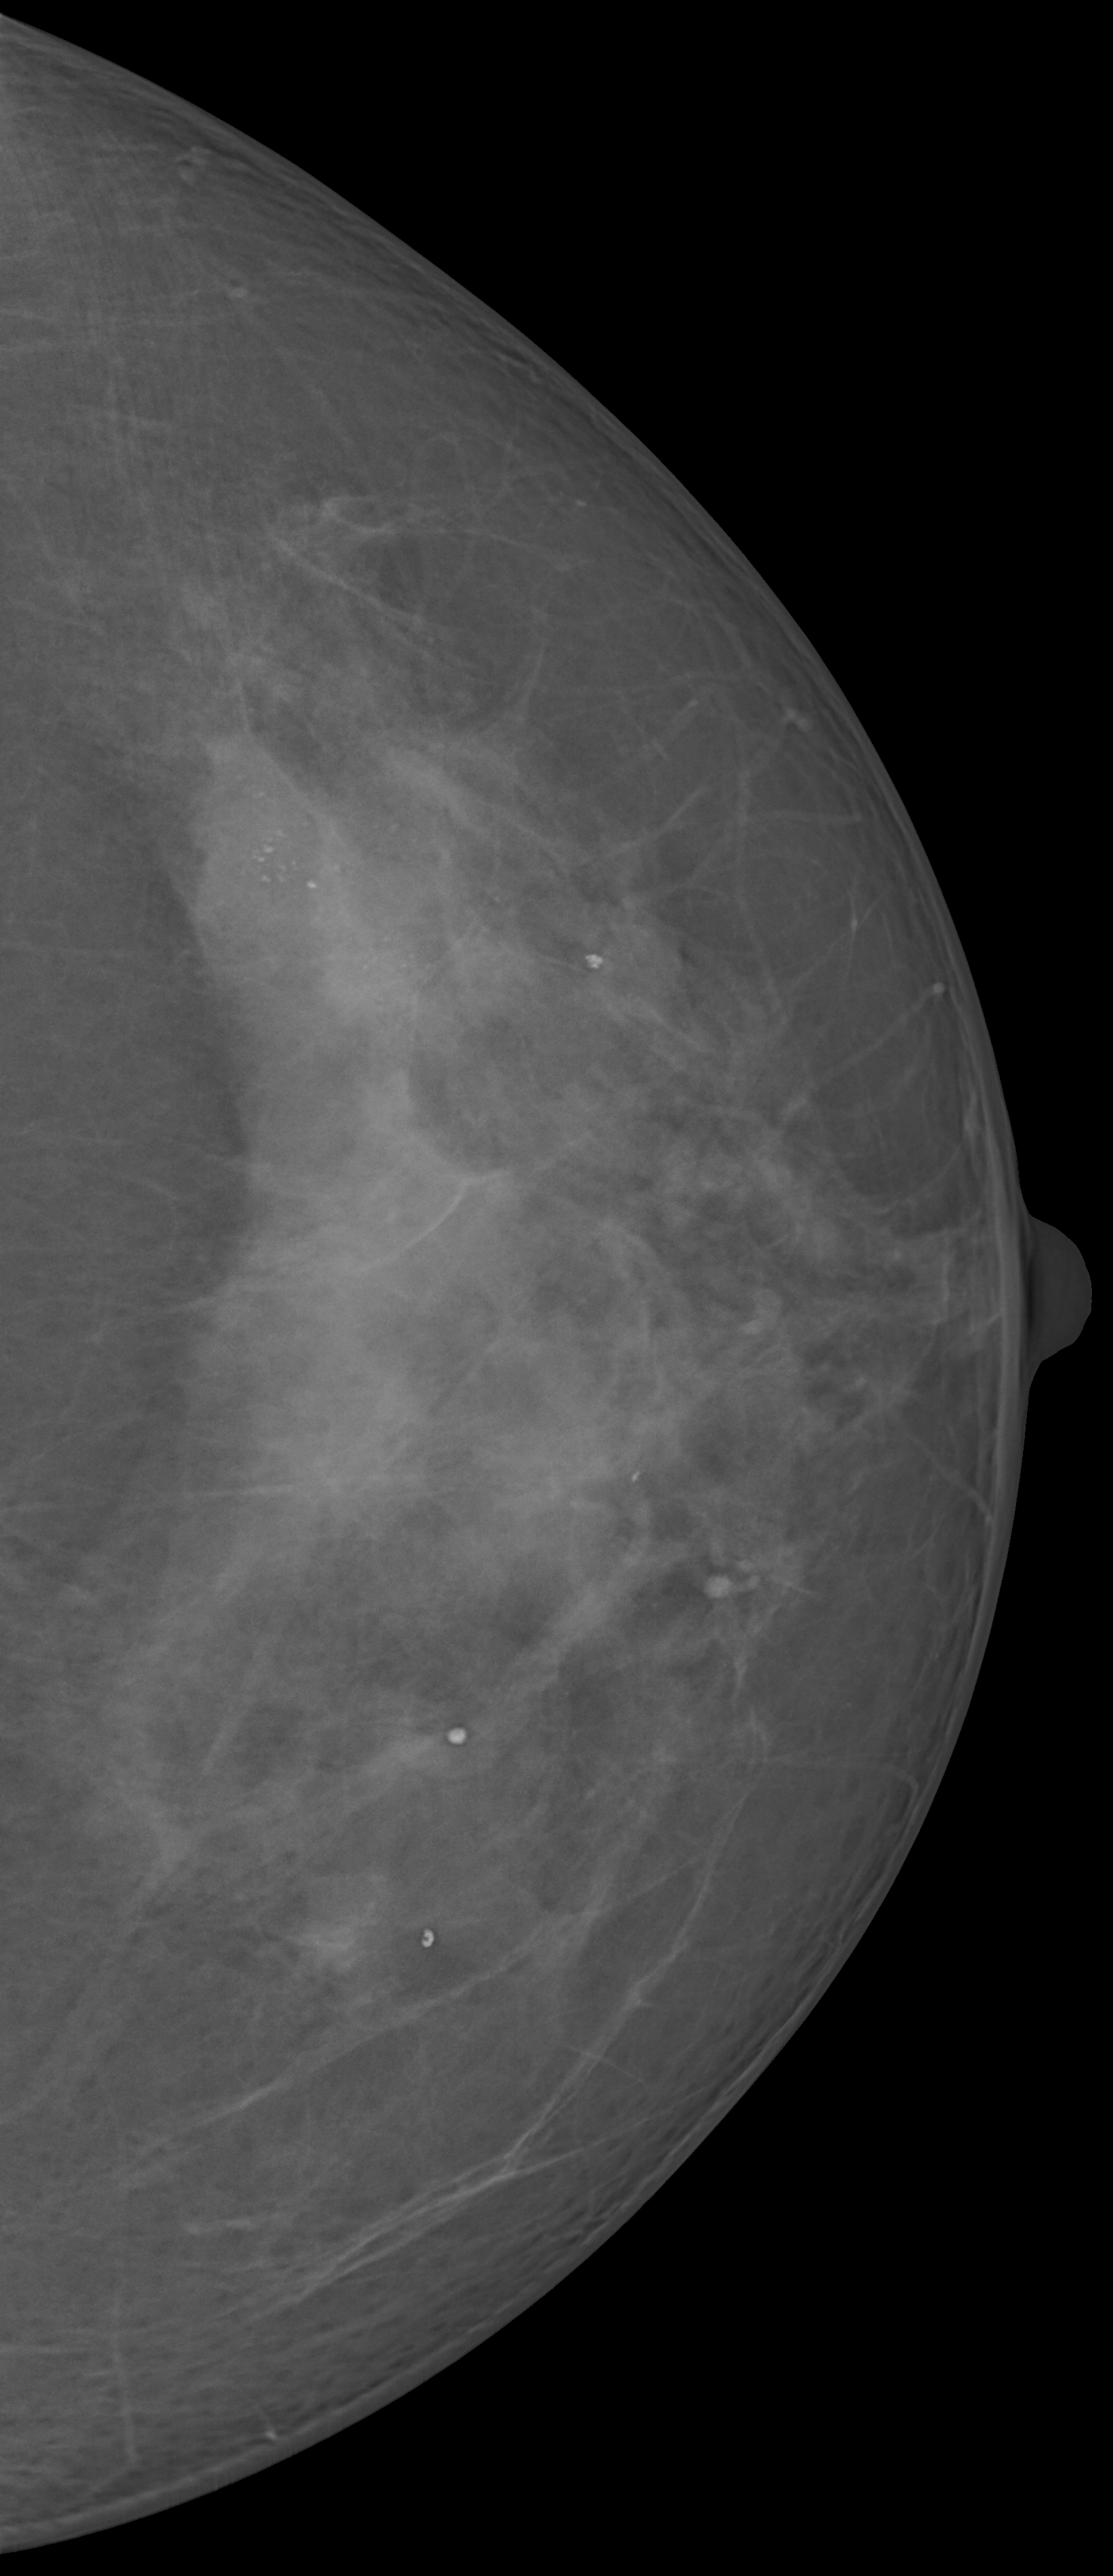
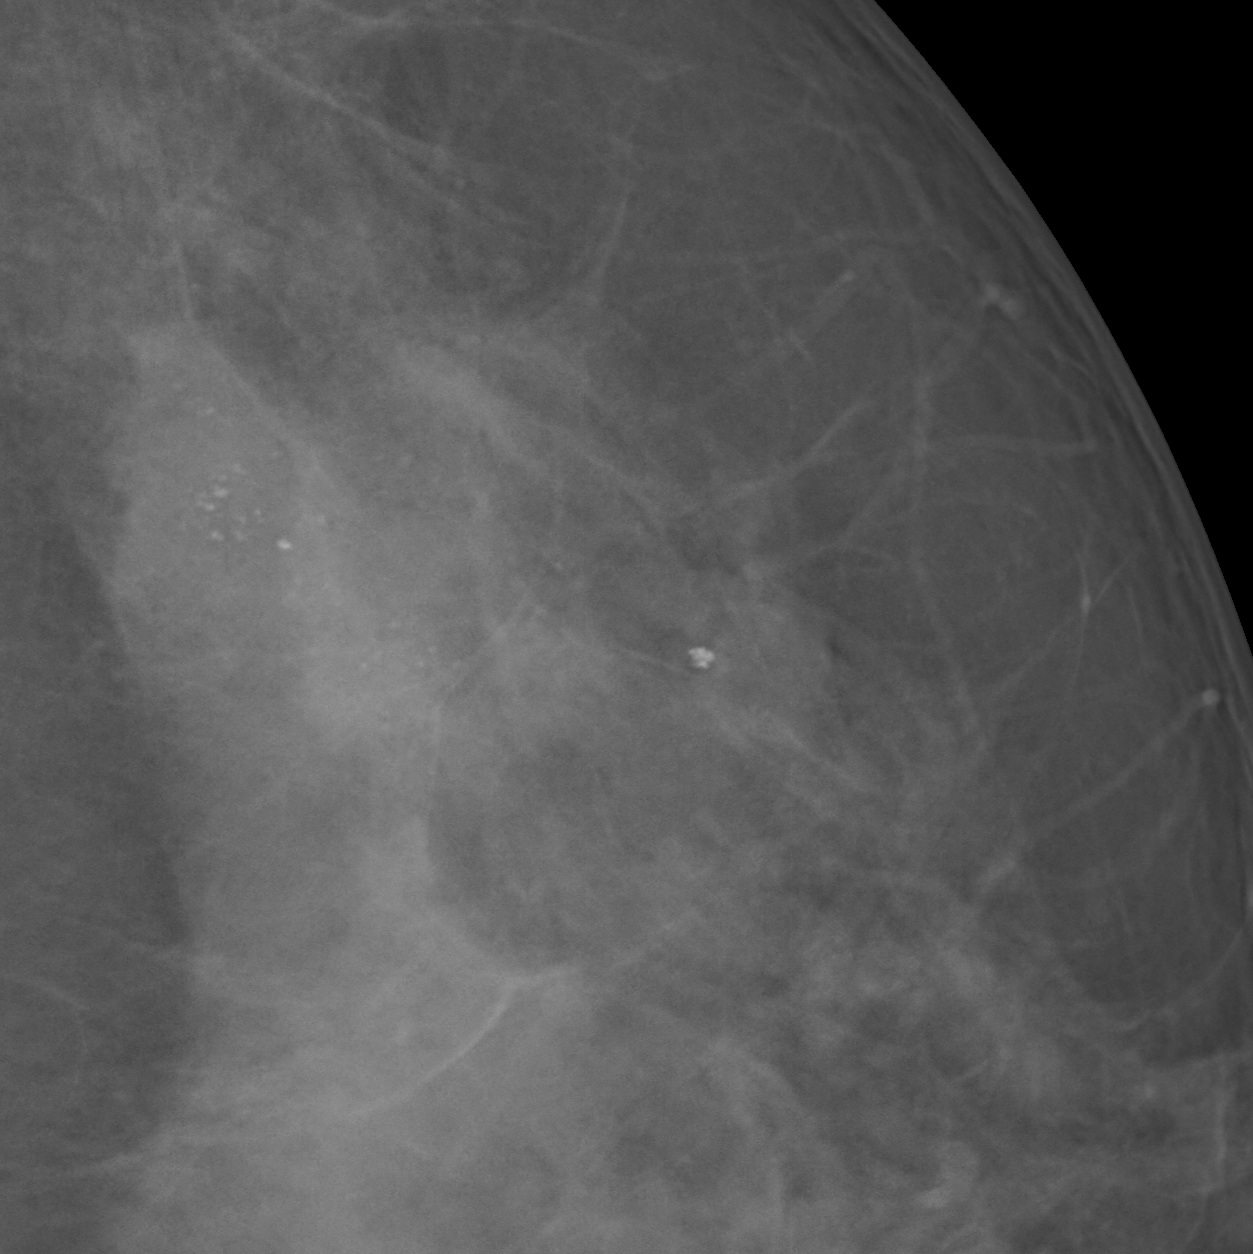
CC view, left breast, digital mammogram.
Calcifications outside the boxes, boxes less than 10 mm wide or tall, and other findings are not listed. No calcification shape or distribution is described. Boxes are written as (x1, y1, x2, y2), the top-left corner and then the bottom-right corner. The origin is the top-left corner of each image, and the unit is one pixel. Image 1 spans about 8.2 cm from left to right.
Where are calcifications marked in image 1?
In image 1, one box marks microcalcifications, at (185, 746, 497, 1027).
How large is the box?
The box measures about 23 x 21 mm (width x height).
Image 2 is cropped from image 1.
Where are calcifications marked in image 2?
The radiologists marked microcalcifications in image 2: (98, 340, 558, 755).